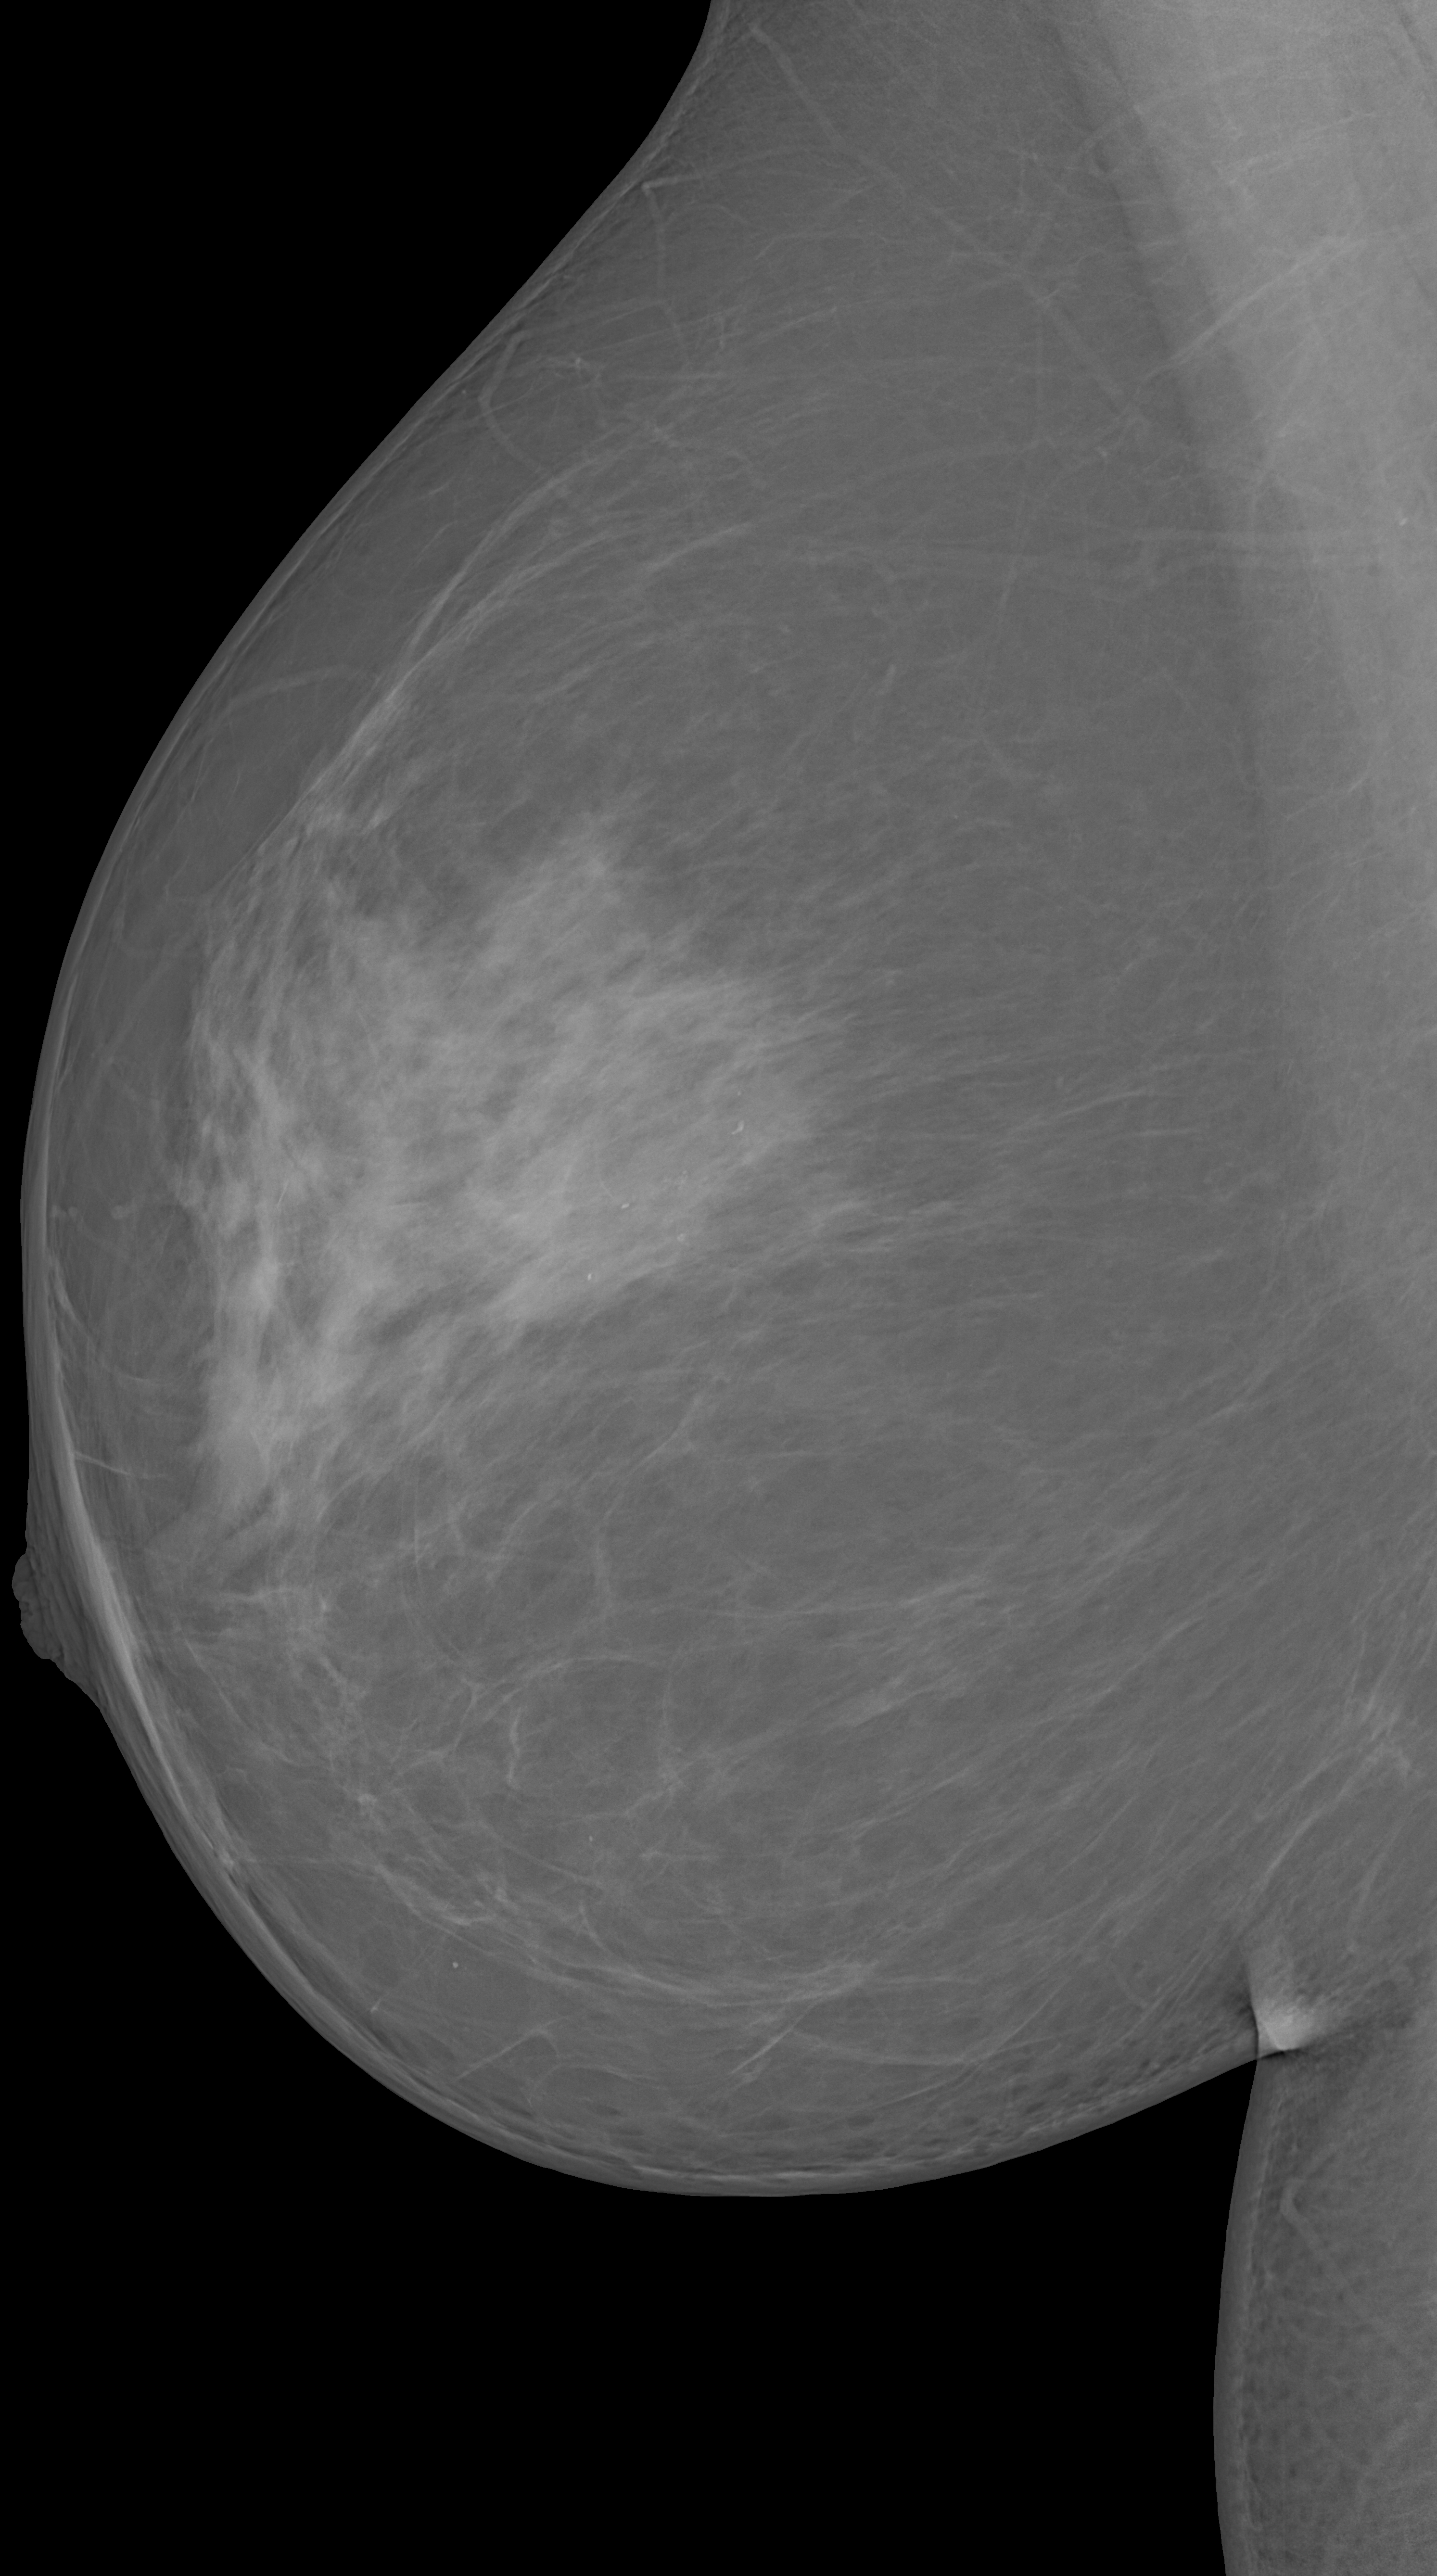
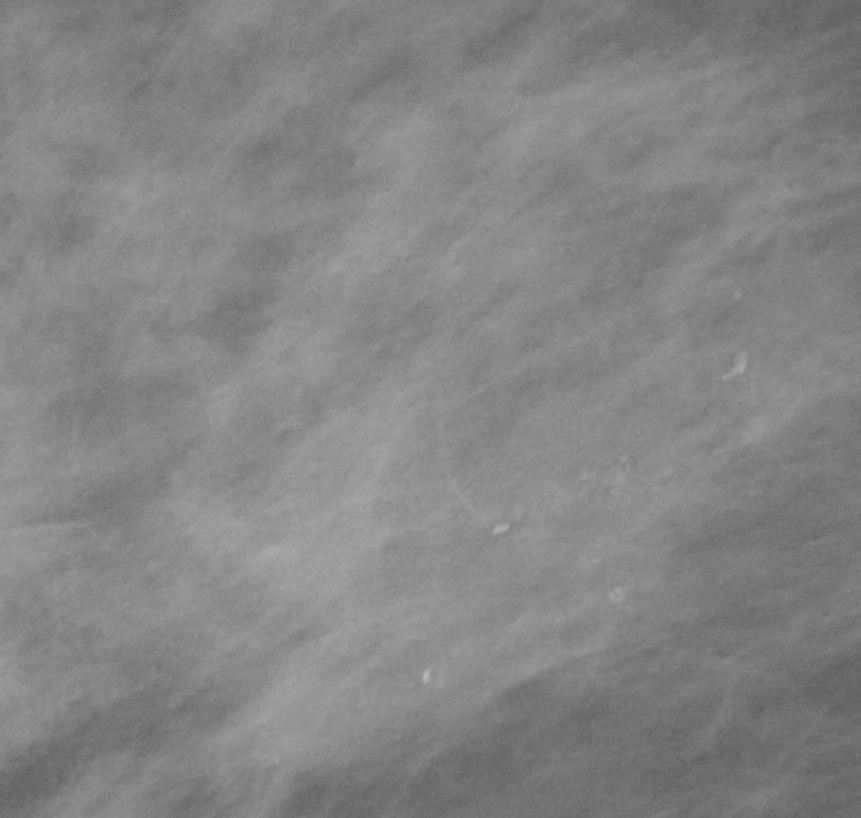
Right mediolateral oblique (MLO) mammogram.
The image comes from a Philips system.
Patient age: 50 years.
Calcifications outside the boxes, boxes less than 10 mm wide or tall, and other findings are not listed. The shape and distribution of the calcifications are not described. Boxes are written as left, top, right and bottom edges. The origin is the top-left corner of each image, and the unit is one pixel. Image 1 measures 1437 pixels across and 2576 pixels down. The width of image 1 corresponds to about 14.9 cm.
In image 1, one box marks microcalcifications, at (left=584, top=1092, right=755, bottom=1297).
Size of the box: about 18 x 21 mm (width x height).
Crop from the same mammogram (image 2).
The marked calcifications lie within (left=414, top=293, right=770, bottom=718) in image 2.